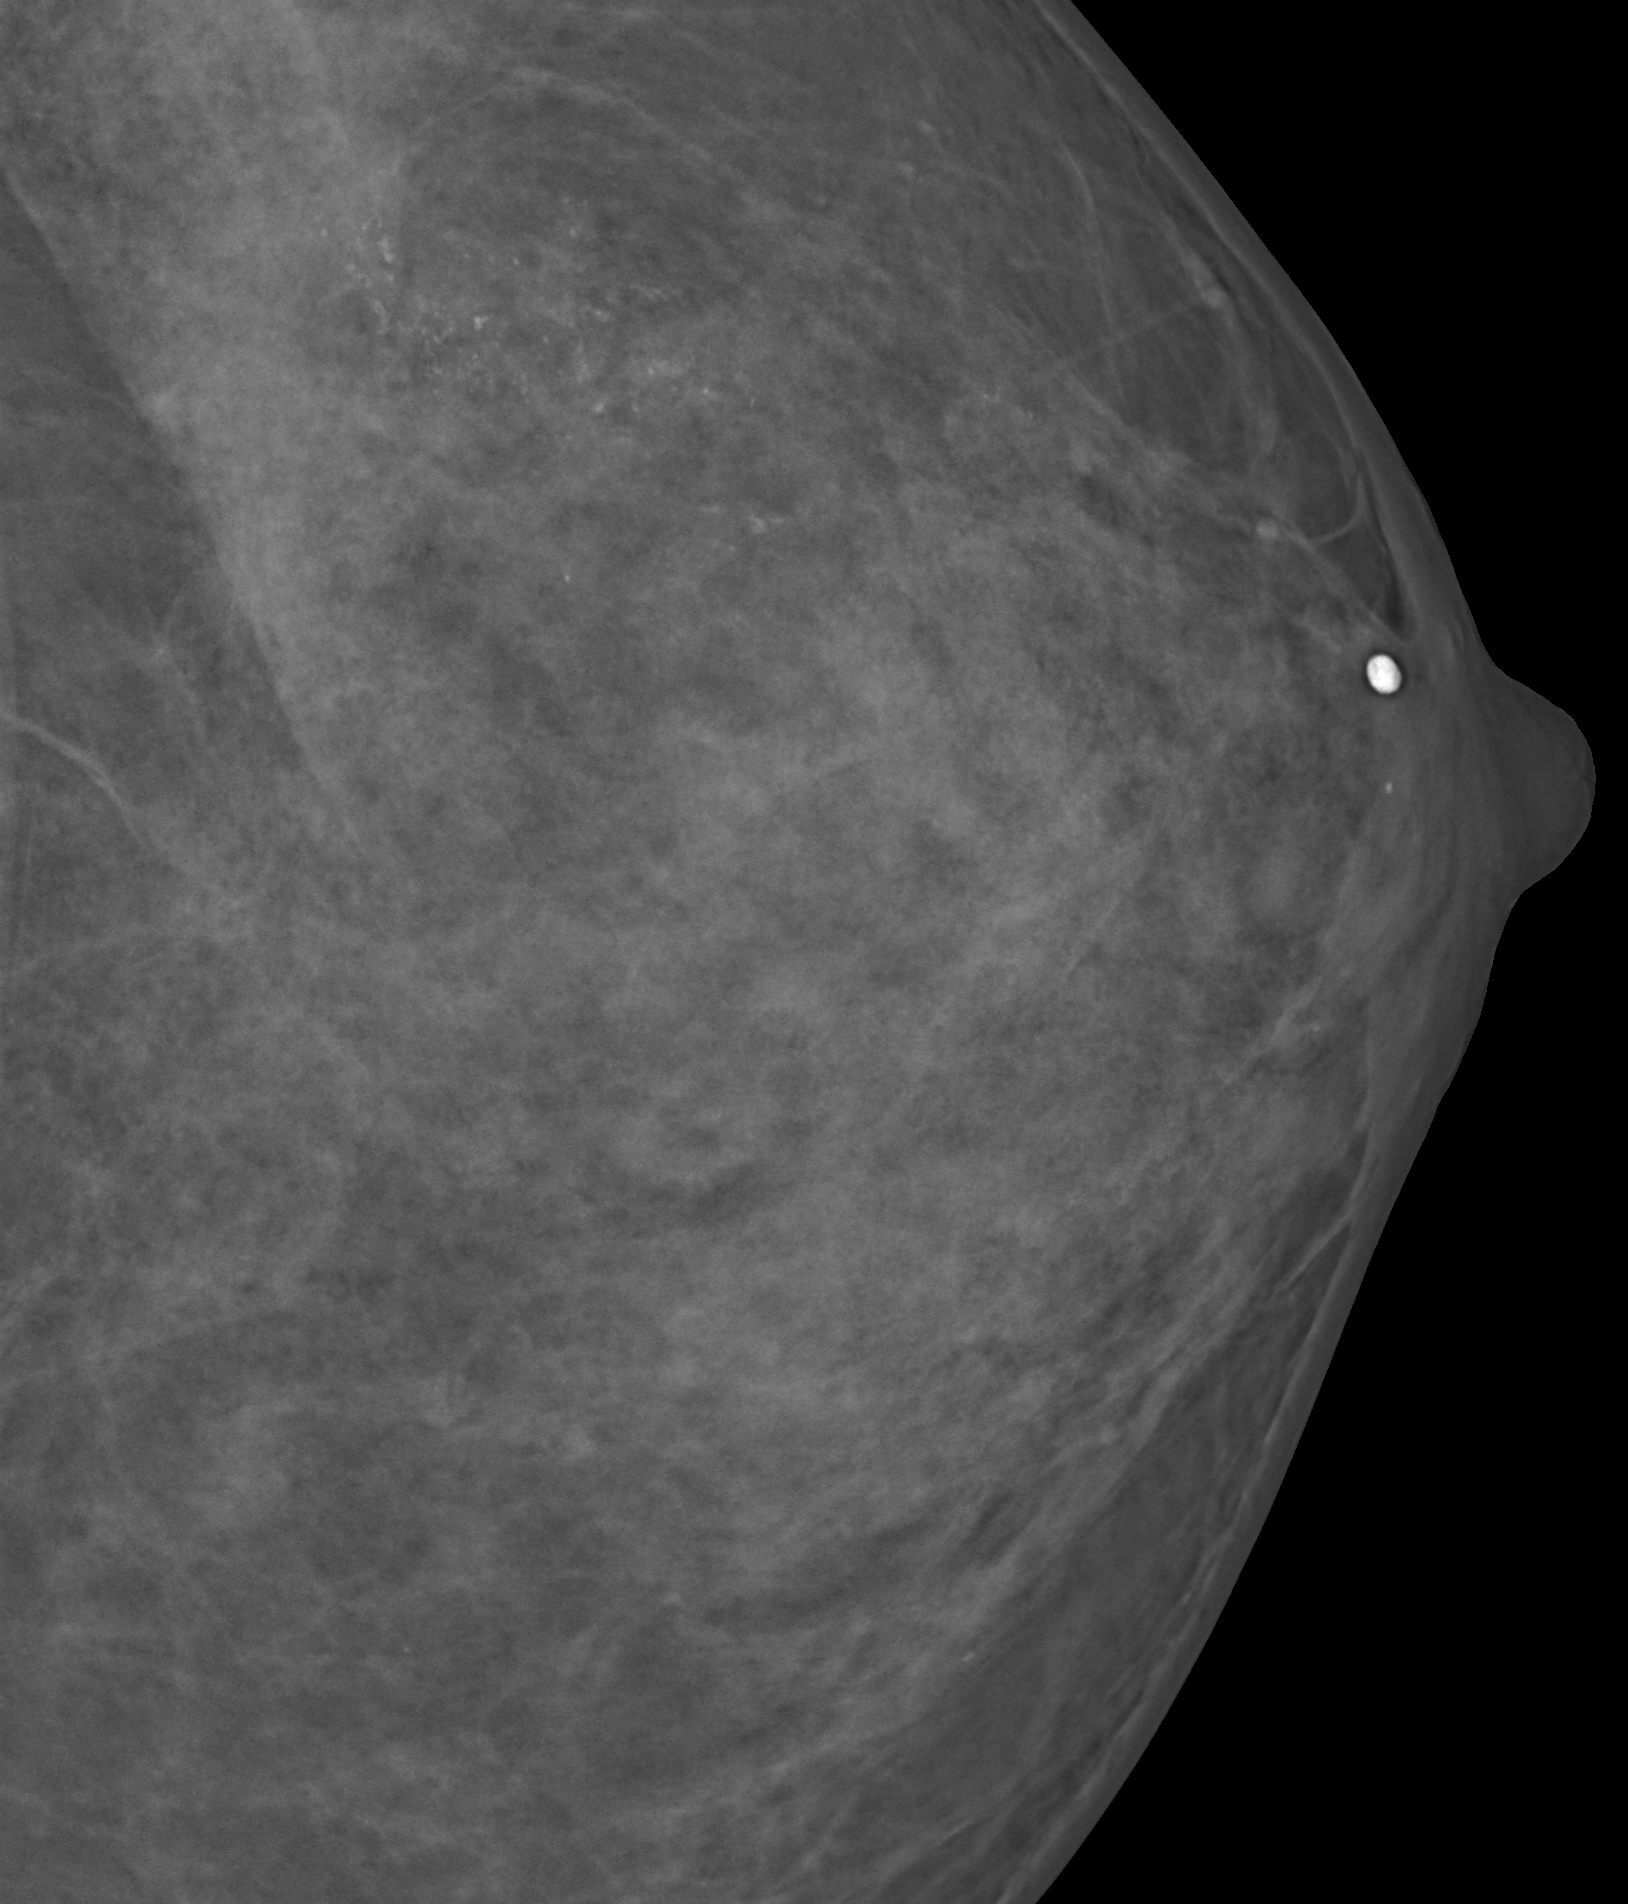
Part of a mammogram, cropped from the full view.
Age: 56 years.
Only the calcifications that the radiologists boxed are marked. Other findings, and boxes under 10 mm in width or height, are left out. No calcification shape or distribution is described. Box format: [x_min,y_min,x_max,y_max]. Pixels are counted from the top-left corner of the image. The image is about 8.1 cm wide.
Marked microcalcifications: [192,119,989,580]
Box size (width x height): about 40 x 23 mm